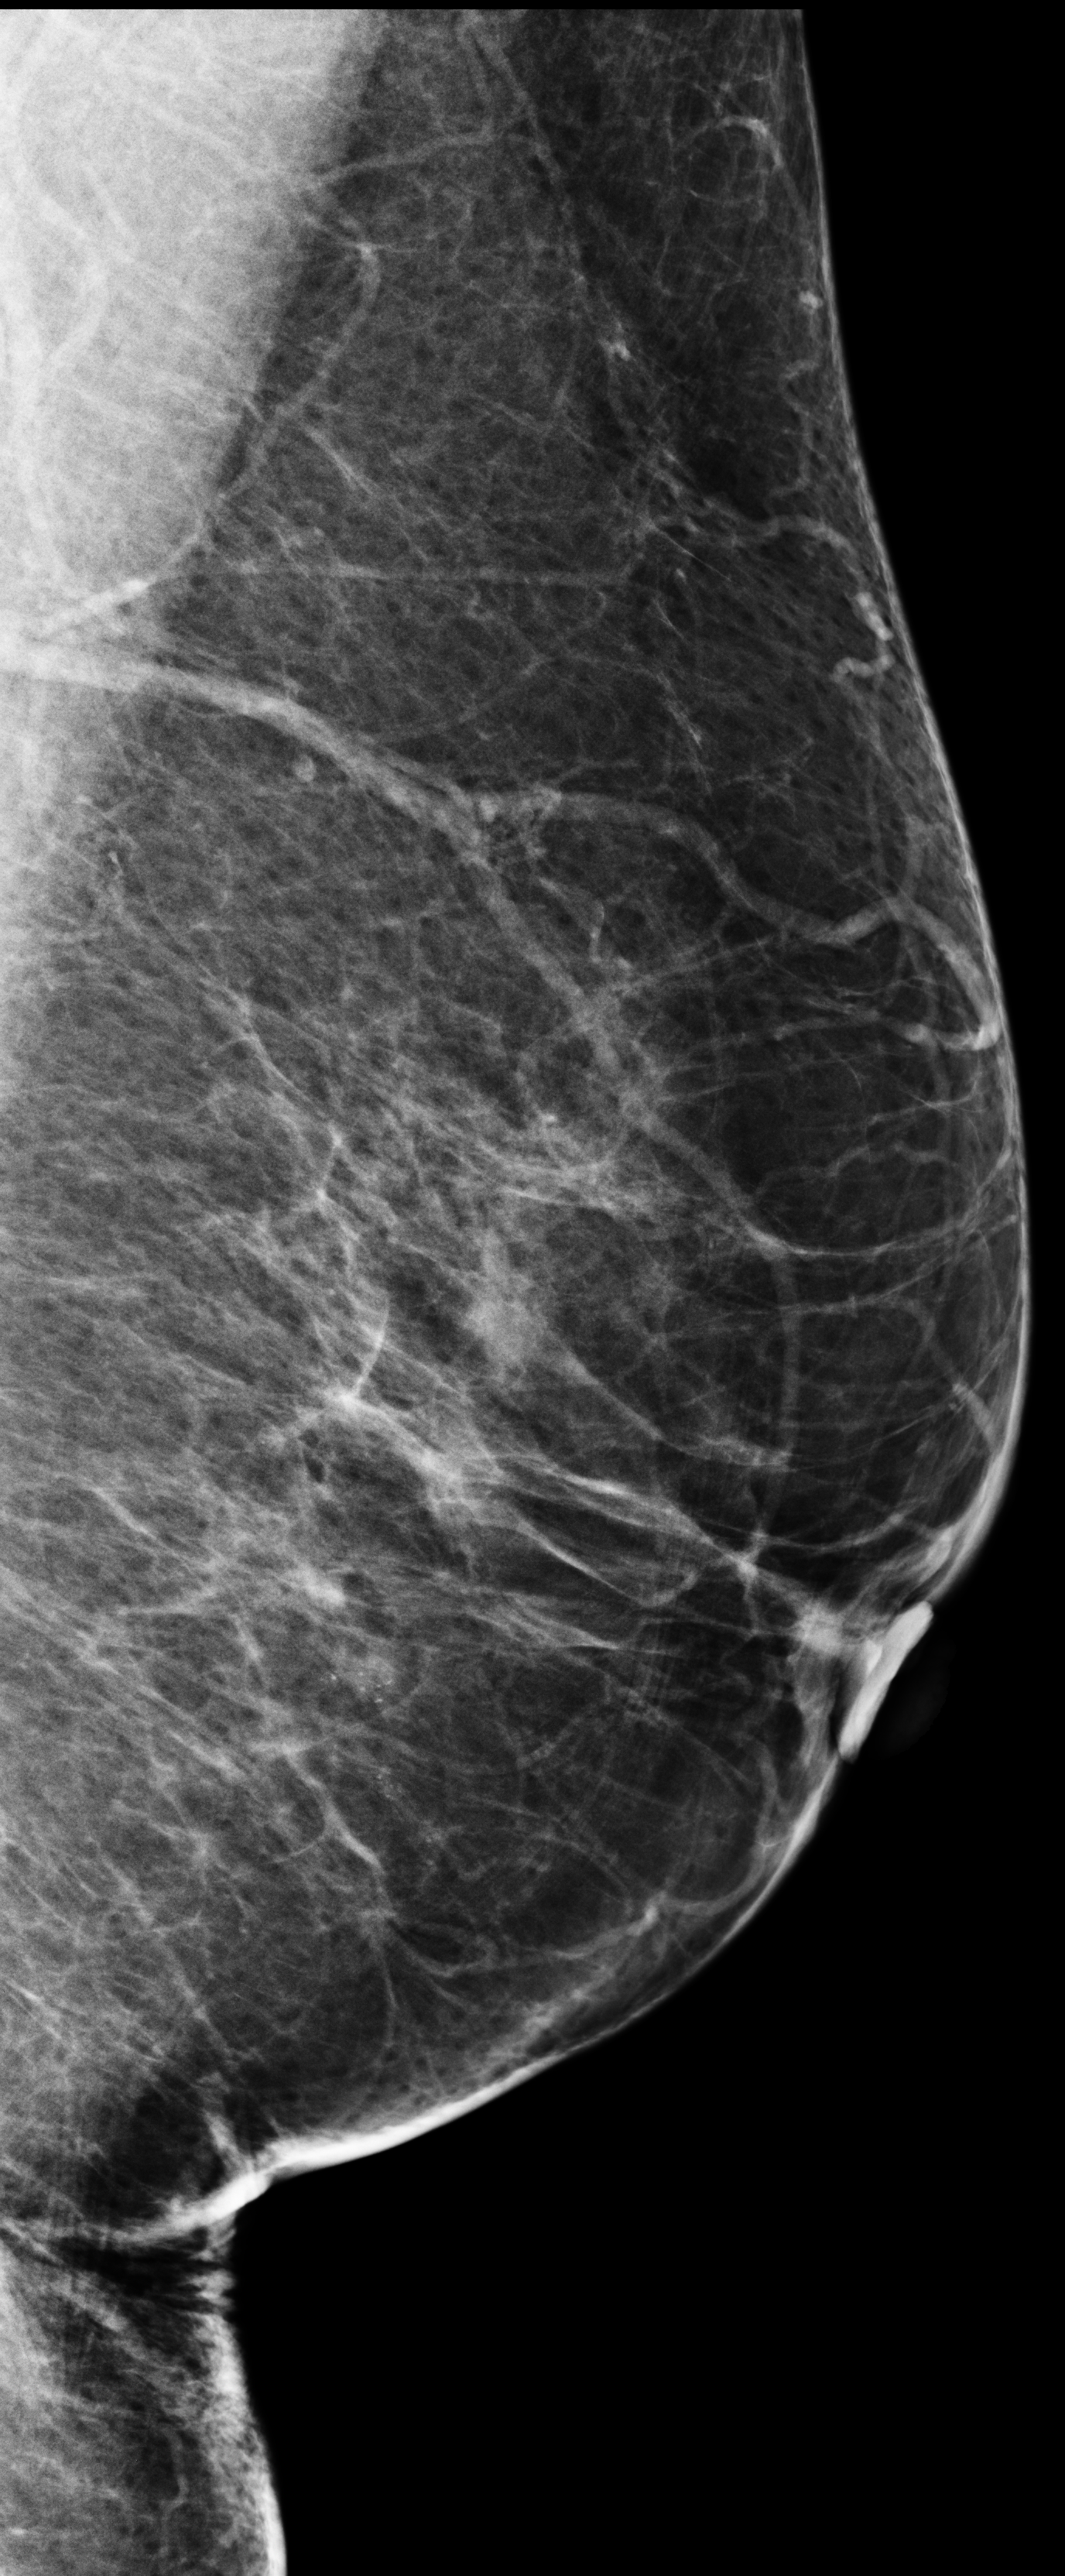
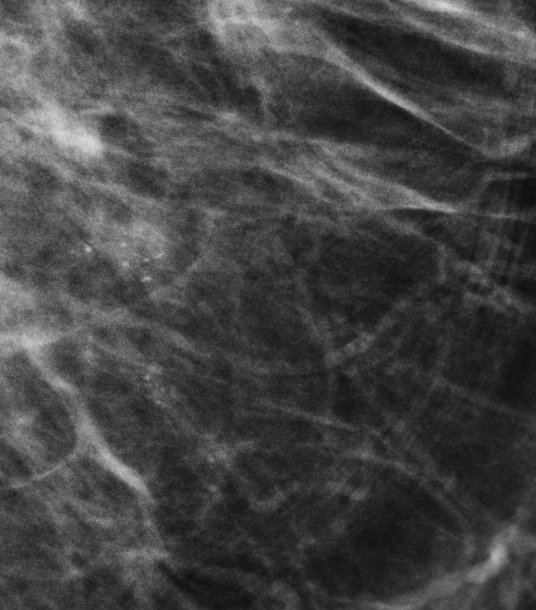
Digital mammography, left breast, MLO projection.
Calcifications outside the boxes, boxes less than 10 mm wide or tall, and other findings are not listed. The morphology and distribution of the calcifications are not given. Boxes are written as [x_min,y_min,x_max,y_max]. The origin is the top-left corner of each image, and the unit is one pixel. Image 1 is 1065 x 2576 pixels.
{"image": 1, "finding": "calcifications", "boxes": [[293,1652,479,1882]]}
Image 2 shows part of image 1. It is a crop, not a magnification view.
{"image": 2, "finding": "calcifications", "boxes": [[35,216,276,513]]}